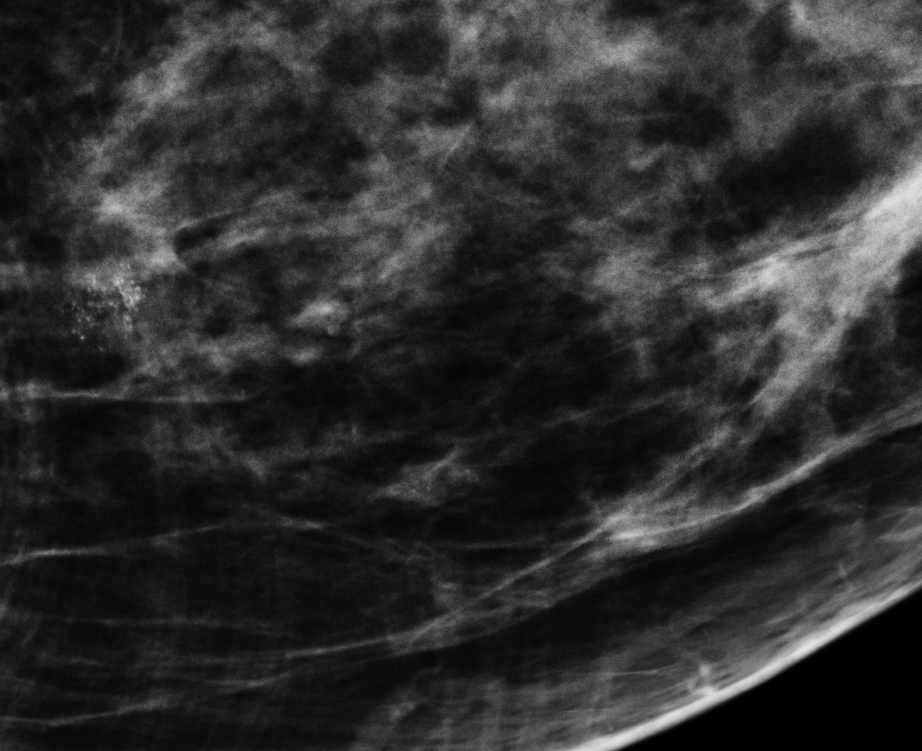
Cropped detail of a digital mammogram.
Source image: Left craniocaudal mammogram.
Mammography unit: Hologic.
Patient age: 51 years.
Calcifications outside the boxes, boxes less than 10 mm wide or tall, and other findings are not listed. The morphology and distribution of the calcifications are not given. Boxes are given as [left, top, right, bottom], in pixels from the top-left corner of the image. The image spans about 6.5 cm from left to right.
Marked microcalcifications: [29, 171, 195, 357]
Box size (width x height): about 12 x 13 mm